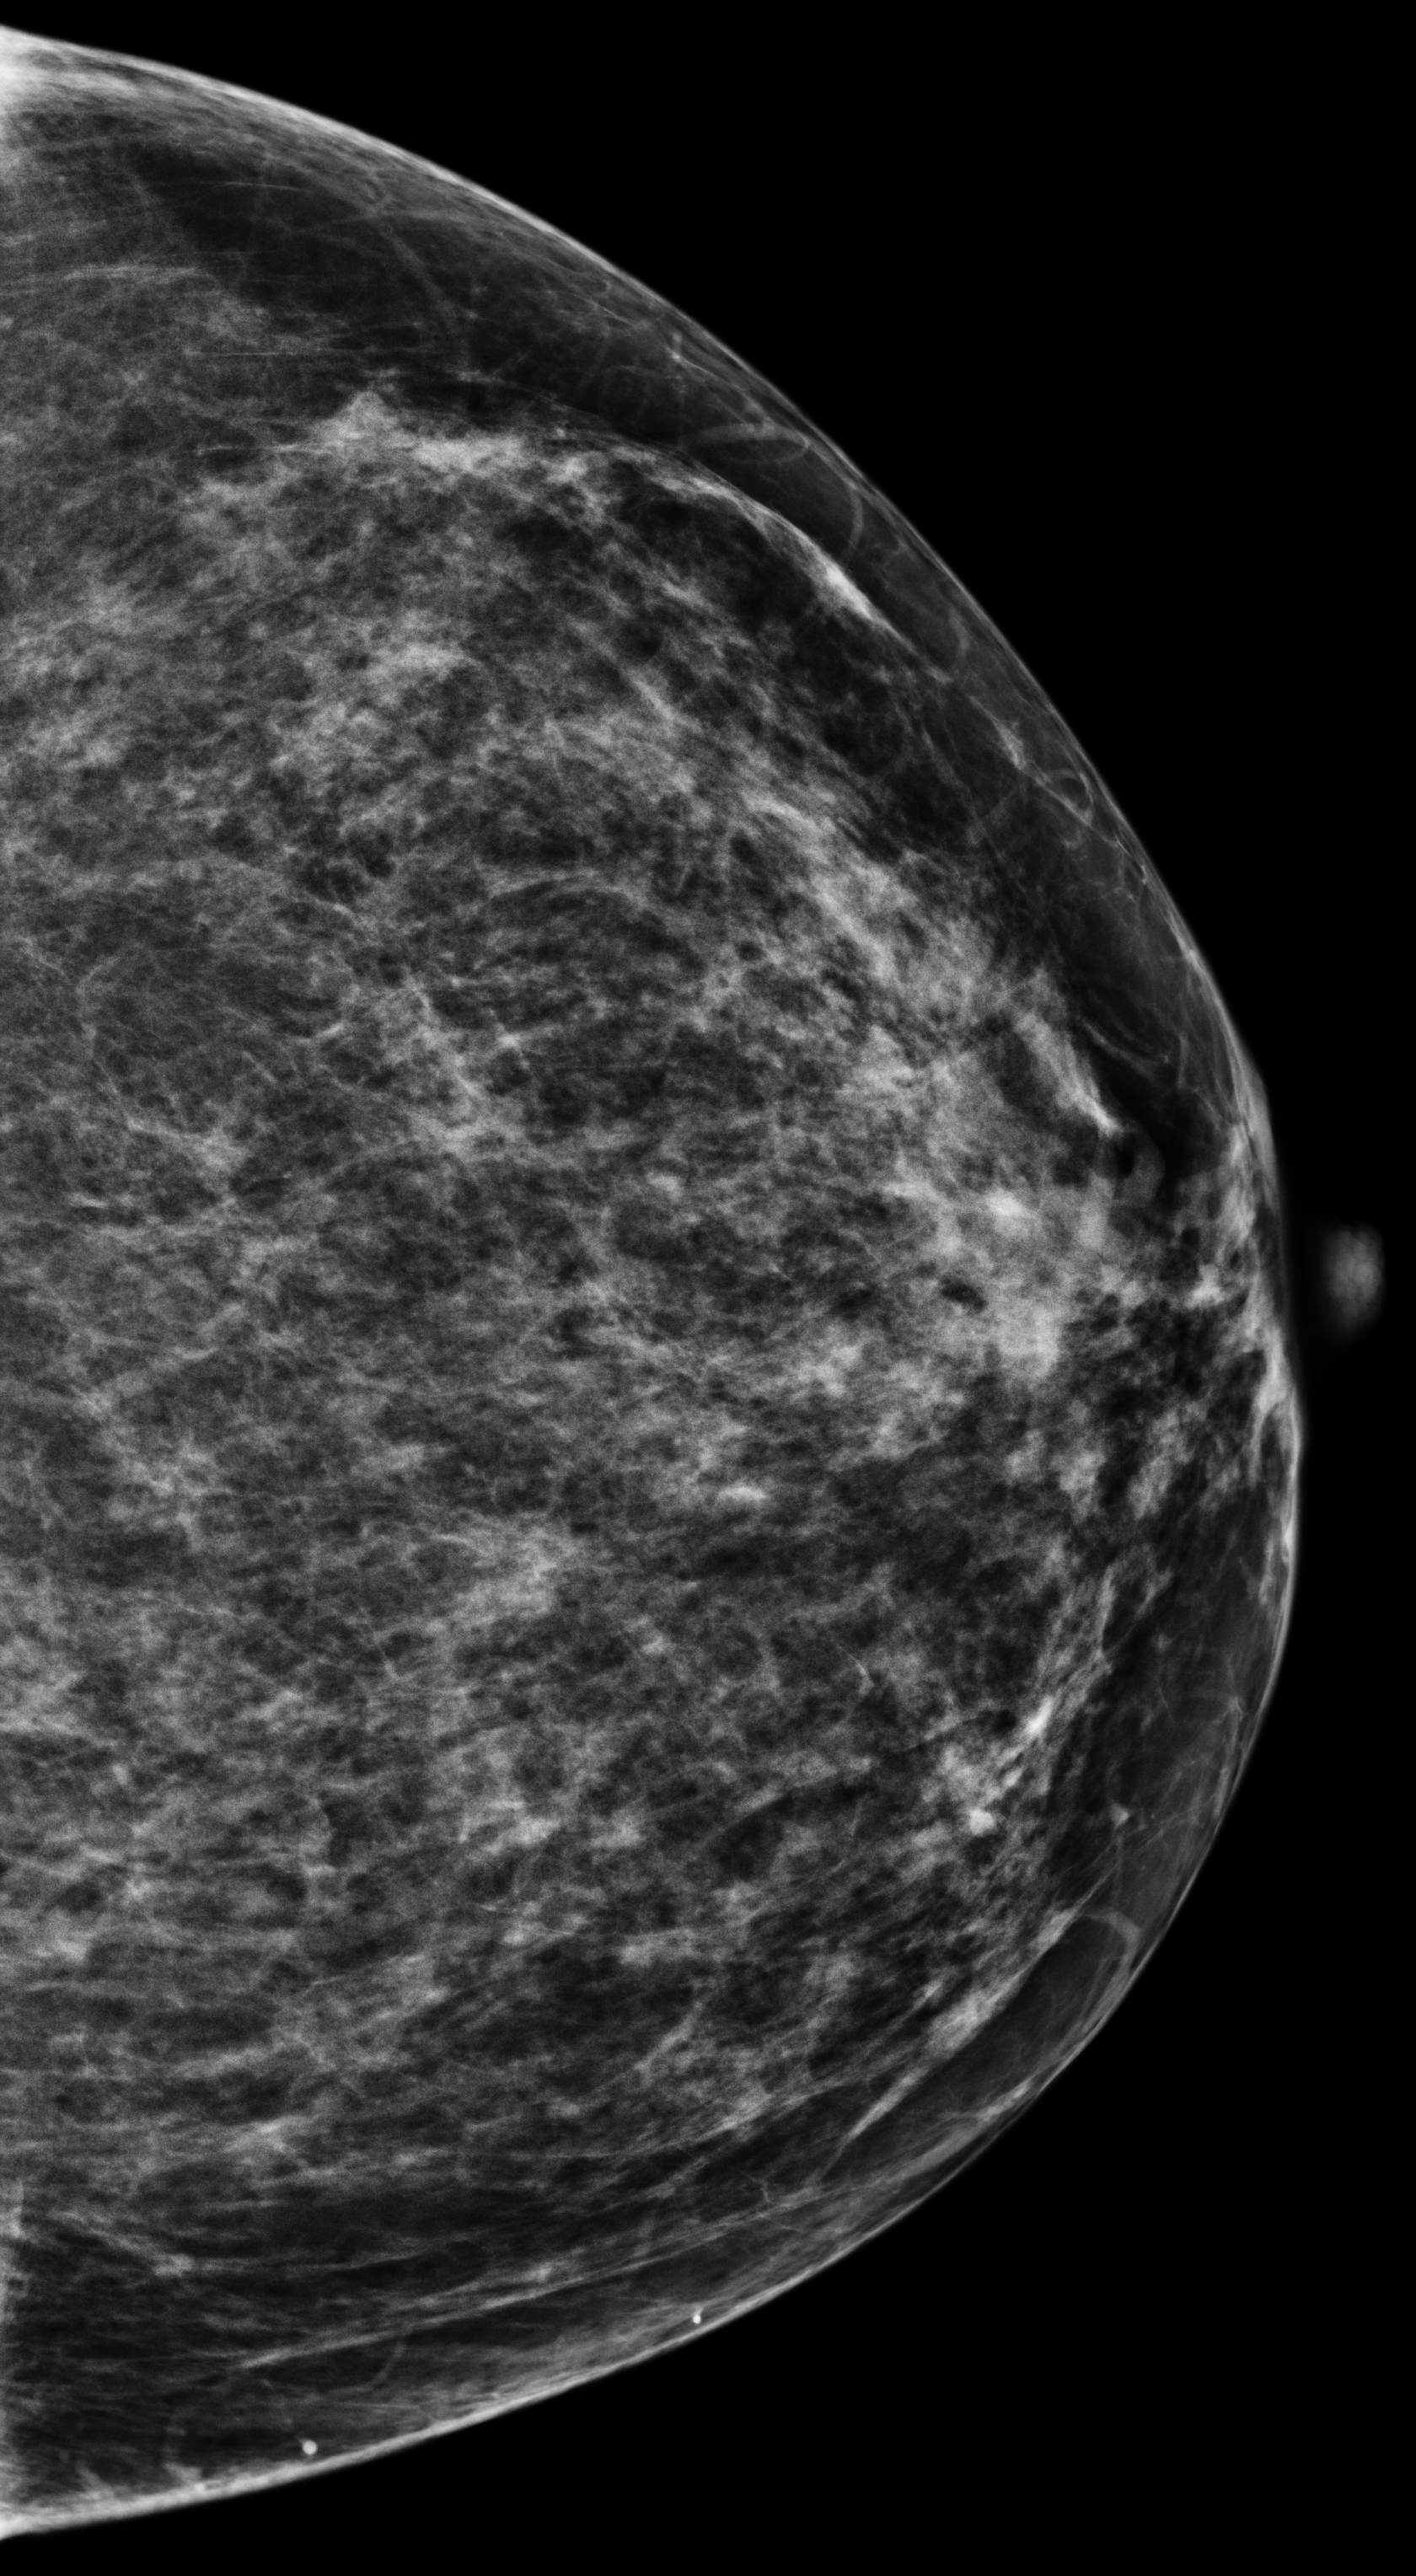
This is the craniocaudal view of the left breast.
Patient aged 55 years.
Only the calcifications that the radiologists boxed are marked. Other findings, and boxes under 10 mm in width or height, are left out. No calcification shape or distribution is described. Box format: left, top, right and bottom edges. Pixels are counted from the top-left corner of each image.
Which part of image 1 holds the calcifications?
Microcalcifications are marked in image 1 (one box): (left=85, top=1404, right=278, bottom=1559).
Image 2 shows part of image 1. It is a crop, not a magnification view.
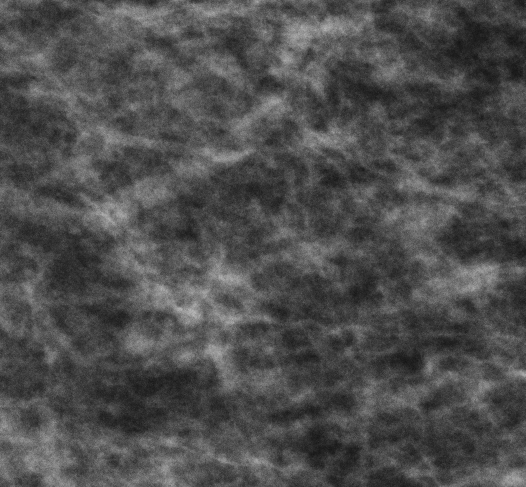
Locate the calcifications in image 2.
Within this crop (image 2) the box around the marked calcifications lies at (left=97, top=216, right=326, bottom=400).